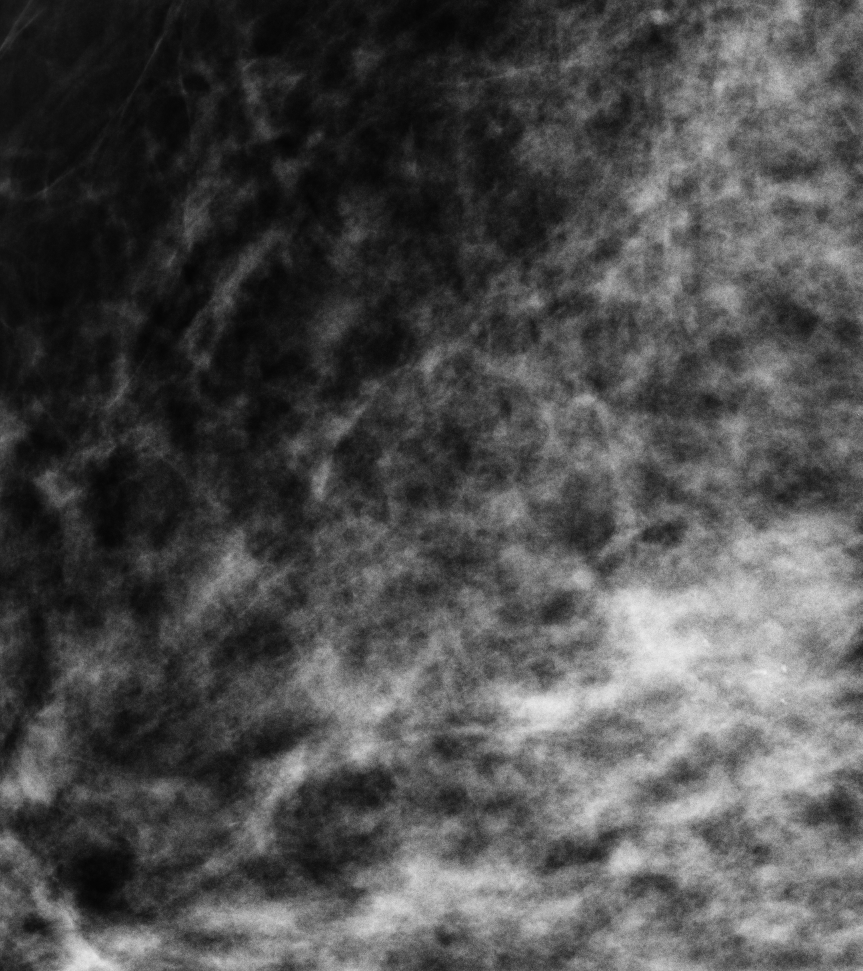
Part of a mammogram, cropped from the full view.
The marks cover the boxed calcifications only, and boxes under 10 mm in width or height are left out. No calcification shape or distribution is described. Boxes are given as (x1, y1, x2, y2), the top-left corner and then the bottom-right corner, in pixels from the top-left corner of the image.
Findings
Marked: microcalcifications, at (654, 578, 845, 795).